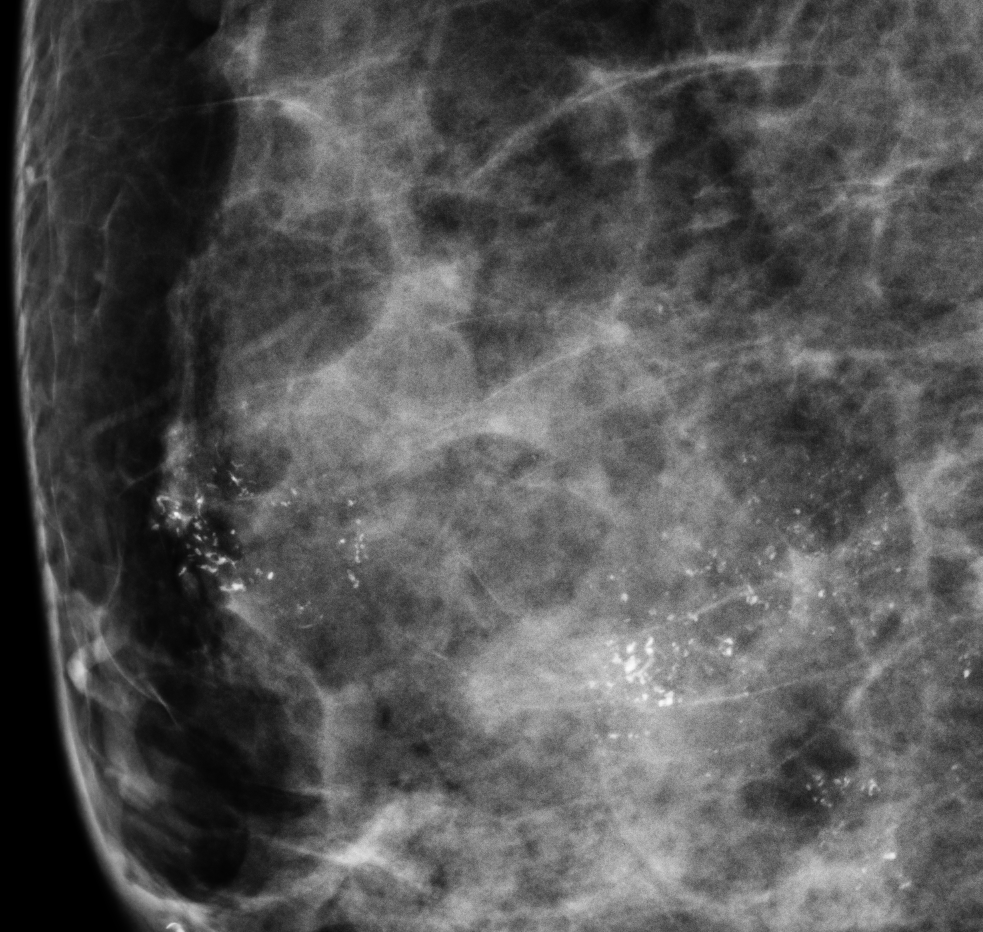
Cropped detail of a digital mammogram.
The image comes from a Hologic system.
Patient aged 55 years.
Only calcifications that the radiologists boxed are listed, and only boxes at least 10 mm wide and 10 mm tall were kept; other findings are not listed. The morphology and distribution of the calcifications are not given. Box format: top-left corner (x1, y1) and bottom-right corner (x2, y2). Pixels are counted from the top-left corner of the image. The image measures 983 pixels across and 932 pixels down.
Marked calcifications: {"x1": 135, "y1": 414, "x2": 378, "y2": 651}; {"x1": 595, "y1": 451, "x2": 983, "y2": 923}